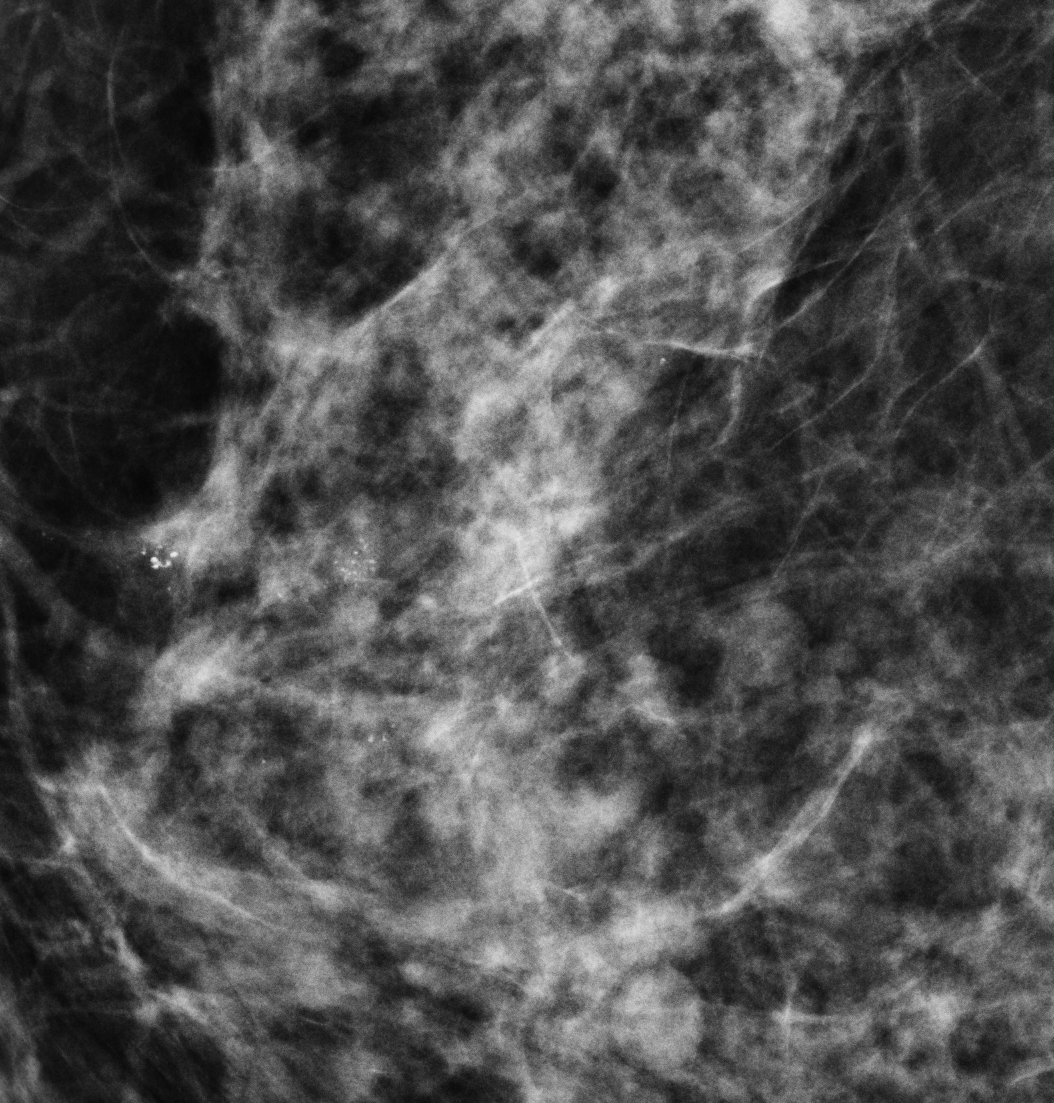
Cropped detail of a digital mammogram.
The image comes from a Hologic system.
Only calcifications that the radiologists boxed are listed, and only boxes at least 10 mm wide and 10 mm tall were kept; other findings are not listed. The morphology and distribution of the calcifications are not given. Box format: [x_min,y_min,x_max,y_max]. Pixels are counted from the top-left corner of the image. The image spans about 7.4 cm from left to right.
{"finding": "calcifications", "boxes": [[263,501,424,776]], "box_sizes": ["11 x 19 mm"]}